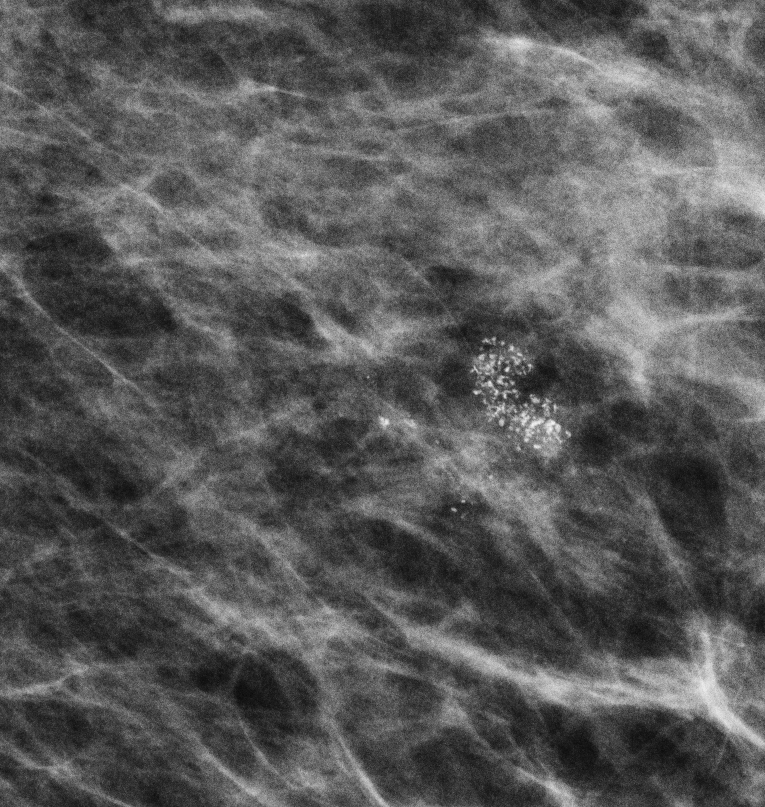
Close-up crop from a mammogram.
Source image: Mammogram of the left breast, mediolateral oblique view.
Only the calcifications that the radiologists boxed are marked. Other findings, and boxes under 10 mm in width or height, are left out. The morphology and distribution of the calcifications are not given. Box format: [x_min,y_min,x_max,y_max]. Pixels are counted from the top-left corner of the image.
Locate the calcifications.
The radiologists marked microcalcifications: [432,319,608,505].